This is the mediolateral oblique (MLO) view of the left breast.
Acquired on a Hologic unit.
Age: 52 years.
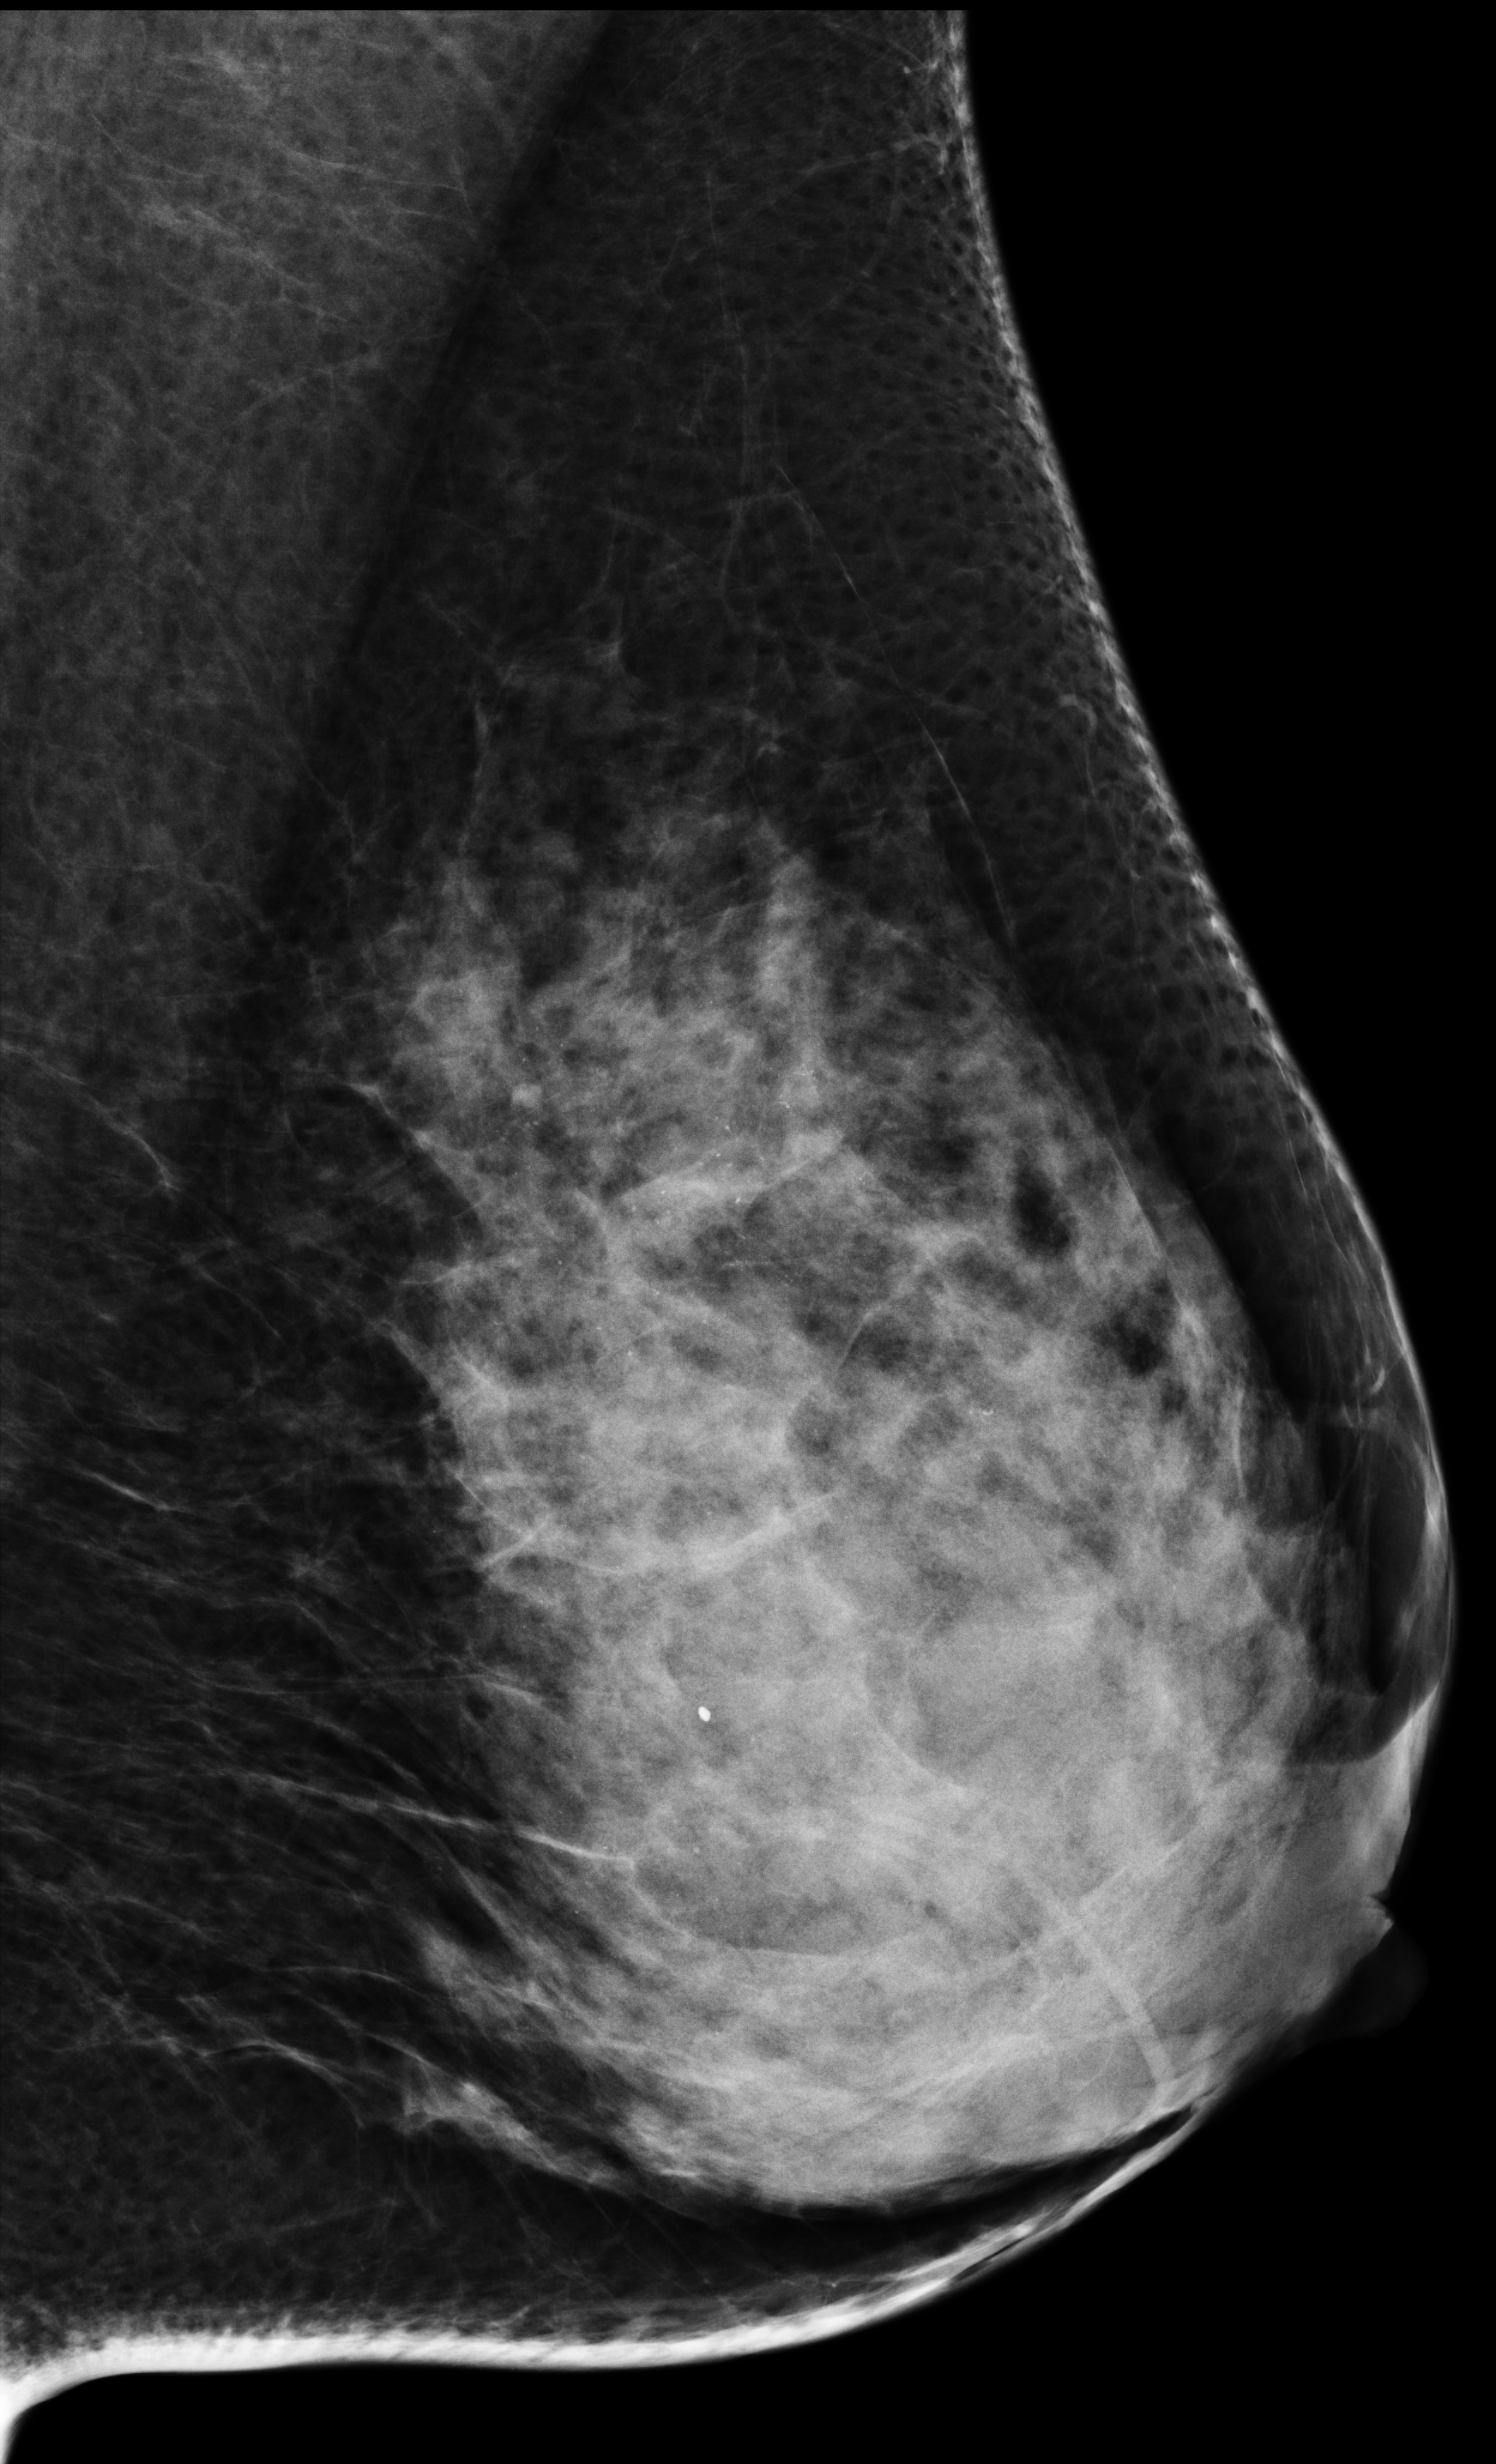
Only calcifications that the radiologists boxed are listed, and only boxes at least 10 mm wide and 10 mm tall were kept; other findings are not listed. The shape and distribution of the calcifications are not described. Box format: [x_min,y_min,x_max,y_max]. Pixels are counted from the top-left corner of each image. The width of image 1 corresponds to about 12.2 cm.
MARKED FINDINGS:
Calcifications are marked in image 1 (one box): [474,933,1022,1501].
Size of the box: about 45 x 46 mm (width x height).
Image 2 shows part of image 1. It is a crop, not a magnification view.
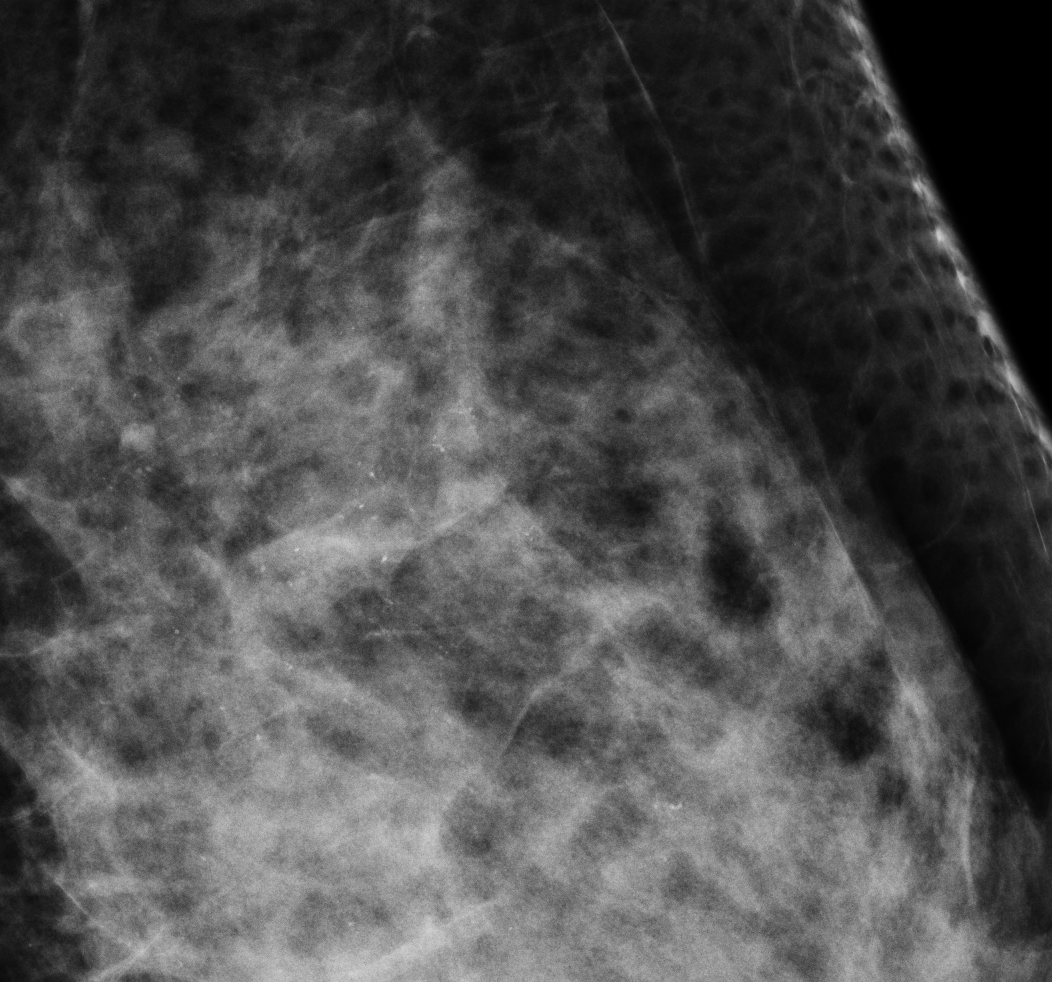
Within this crop (image 2) the box around the marked calcifications lies at [77,247,716,909].